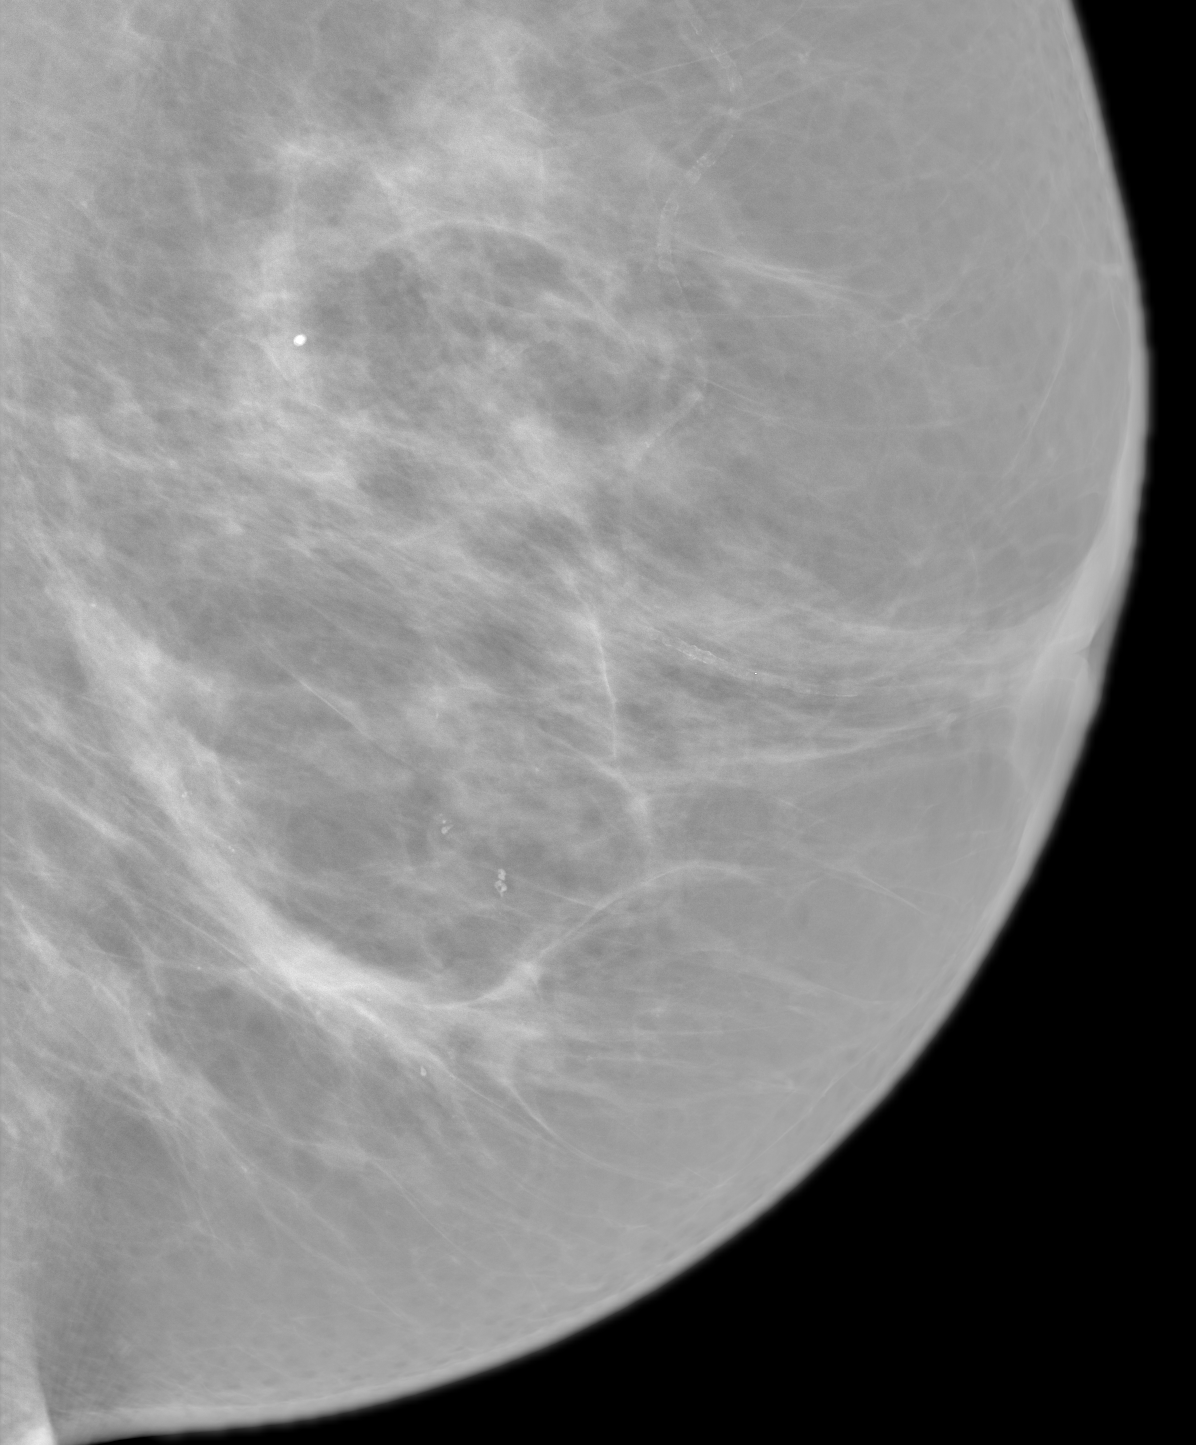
Cropped detail of a digital mammogram.
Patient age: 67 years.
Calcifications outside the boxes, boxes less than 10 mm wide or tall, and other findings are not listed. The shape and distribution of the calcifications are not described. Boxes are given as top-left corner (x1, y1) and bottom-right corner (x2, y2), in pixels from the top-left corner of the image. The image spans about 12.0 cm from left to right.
Marked microcalcifications: {"x1": 151, "y1": 790, "x2": 546, "y2": 1100}
Box size (width x height): about 40 x 31 mm